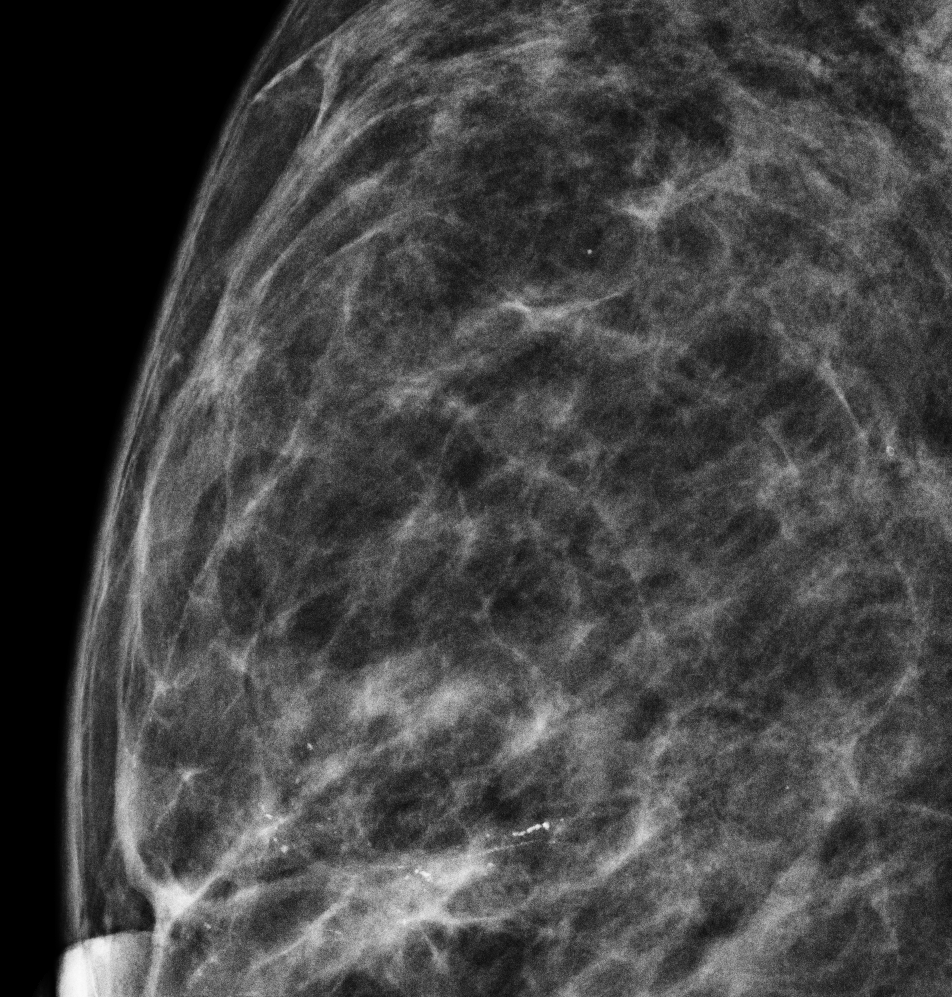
Cropped detail of a digital mammogram.
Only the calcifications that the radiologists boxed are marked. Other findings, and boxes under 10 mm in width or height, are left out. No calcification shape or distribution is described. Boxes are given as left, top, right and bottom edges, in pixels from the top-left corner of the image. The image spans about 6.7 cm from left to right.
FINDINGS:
Calcifications are marked (one box): (left=233, top=695, right=589, bottom=948).
Size of the box: about 25 x 18 mm (width x height).